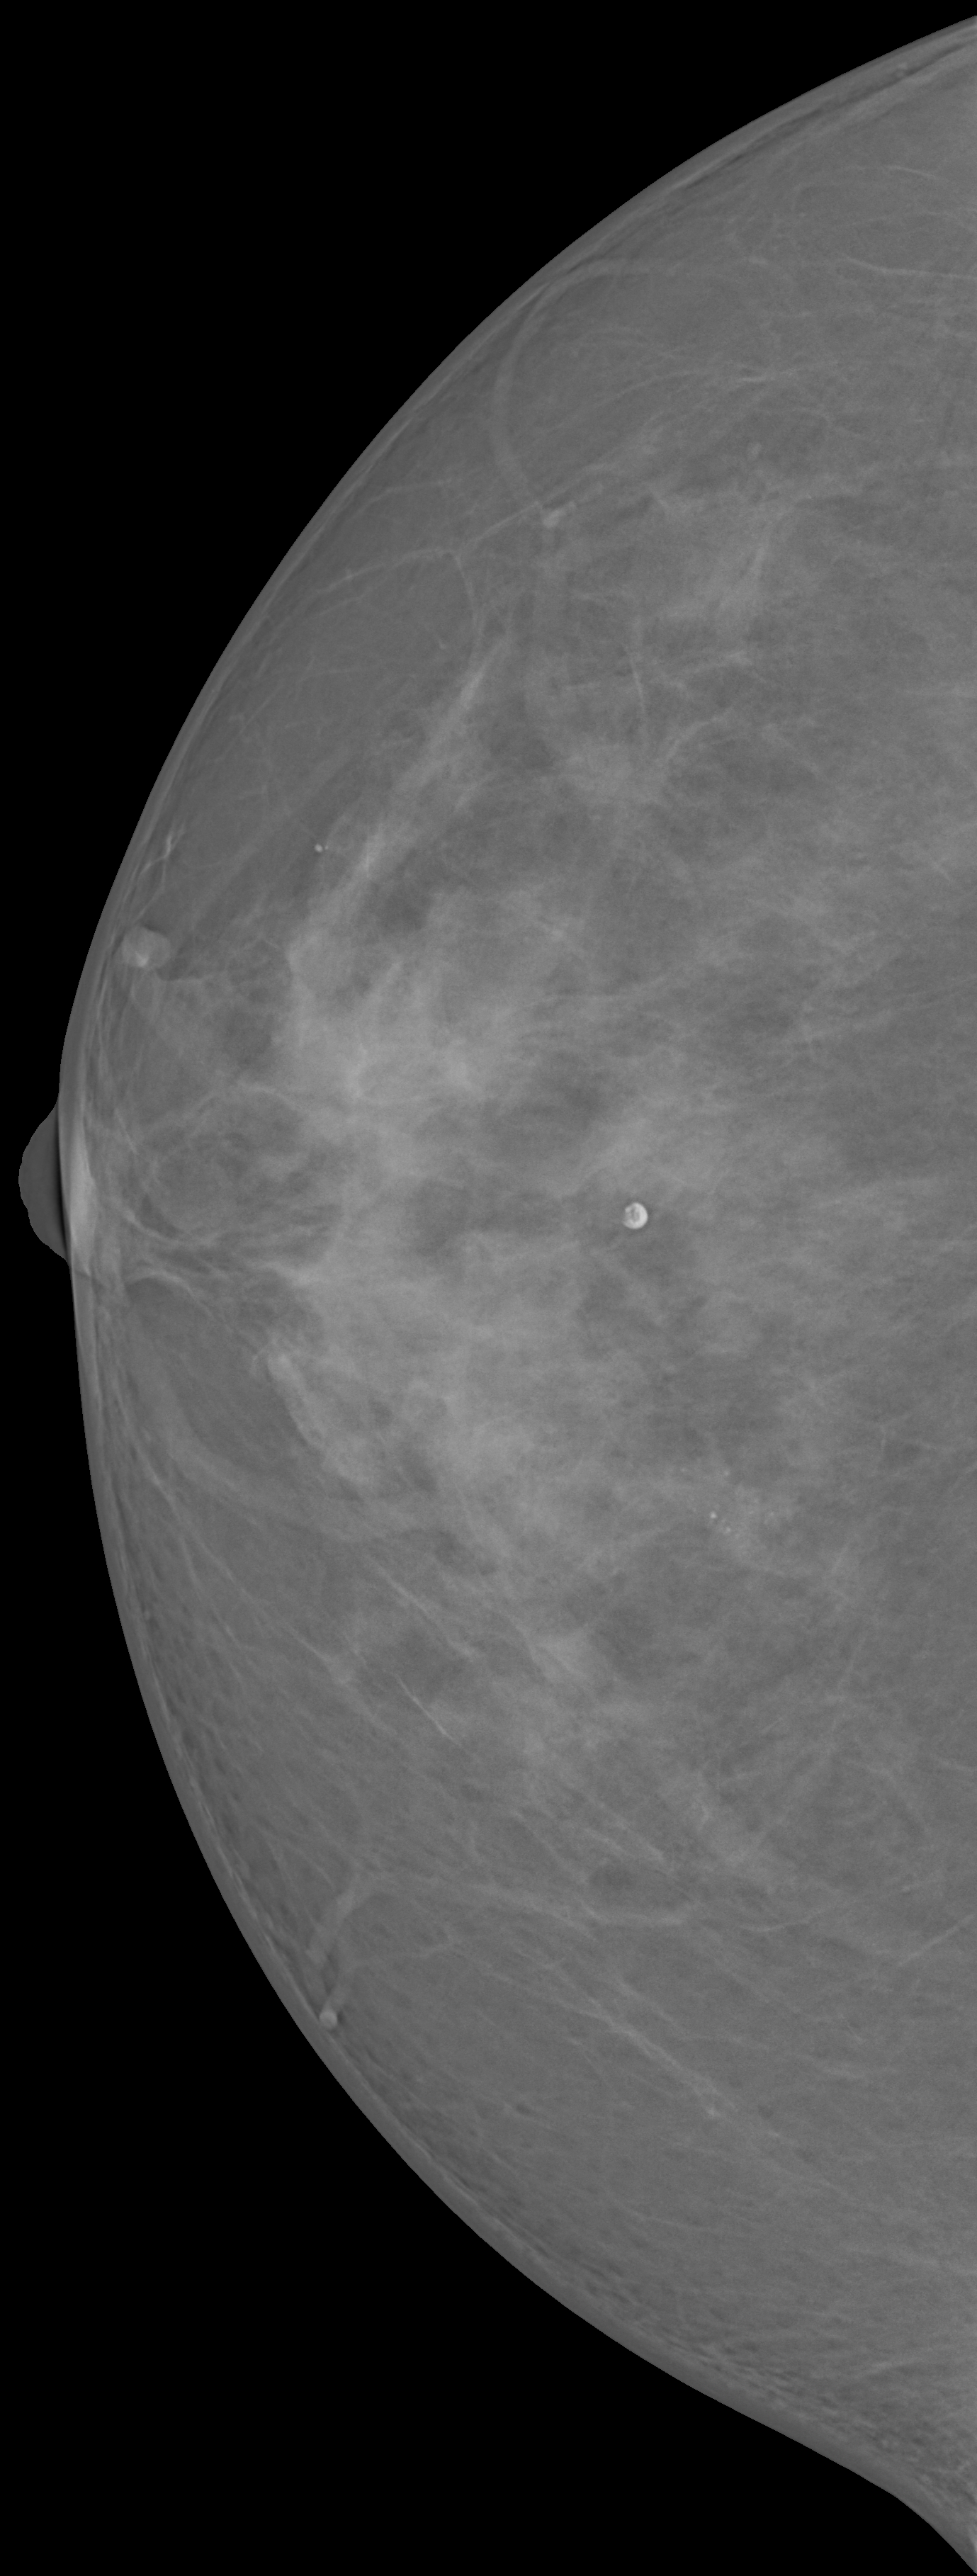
This is the craniocaudal (CC) view of the right breast.
Acquired on a Philips unit.
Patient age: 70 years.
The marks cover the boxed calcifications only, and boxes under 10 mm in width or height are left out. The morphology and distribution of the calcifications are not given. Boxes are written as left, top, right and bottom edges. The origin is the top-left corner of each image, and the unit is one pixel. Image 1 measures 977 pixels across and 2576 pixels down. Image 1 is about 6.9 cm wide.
Marked microcalcifications in image 1: {"left": 638, "top": 1454, "right": 828, "bottom": 1600}
Box size (width x height): about 13 x 10 mm
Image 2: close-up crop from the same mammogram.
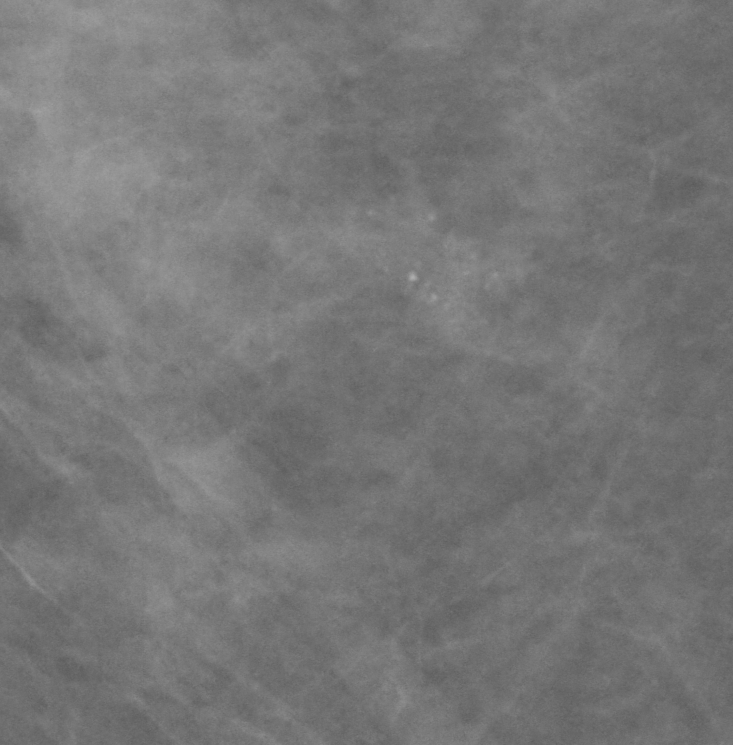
Marked microcalcifications in image 2: {"left": 307, "top": 190, "right": 574, "bottom": 396}